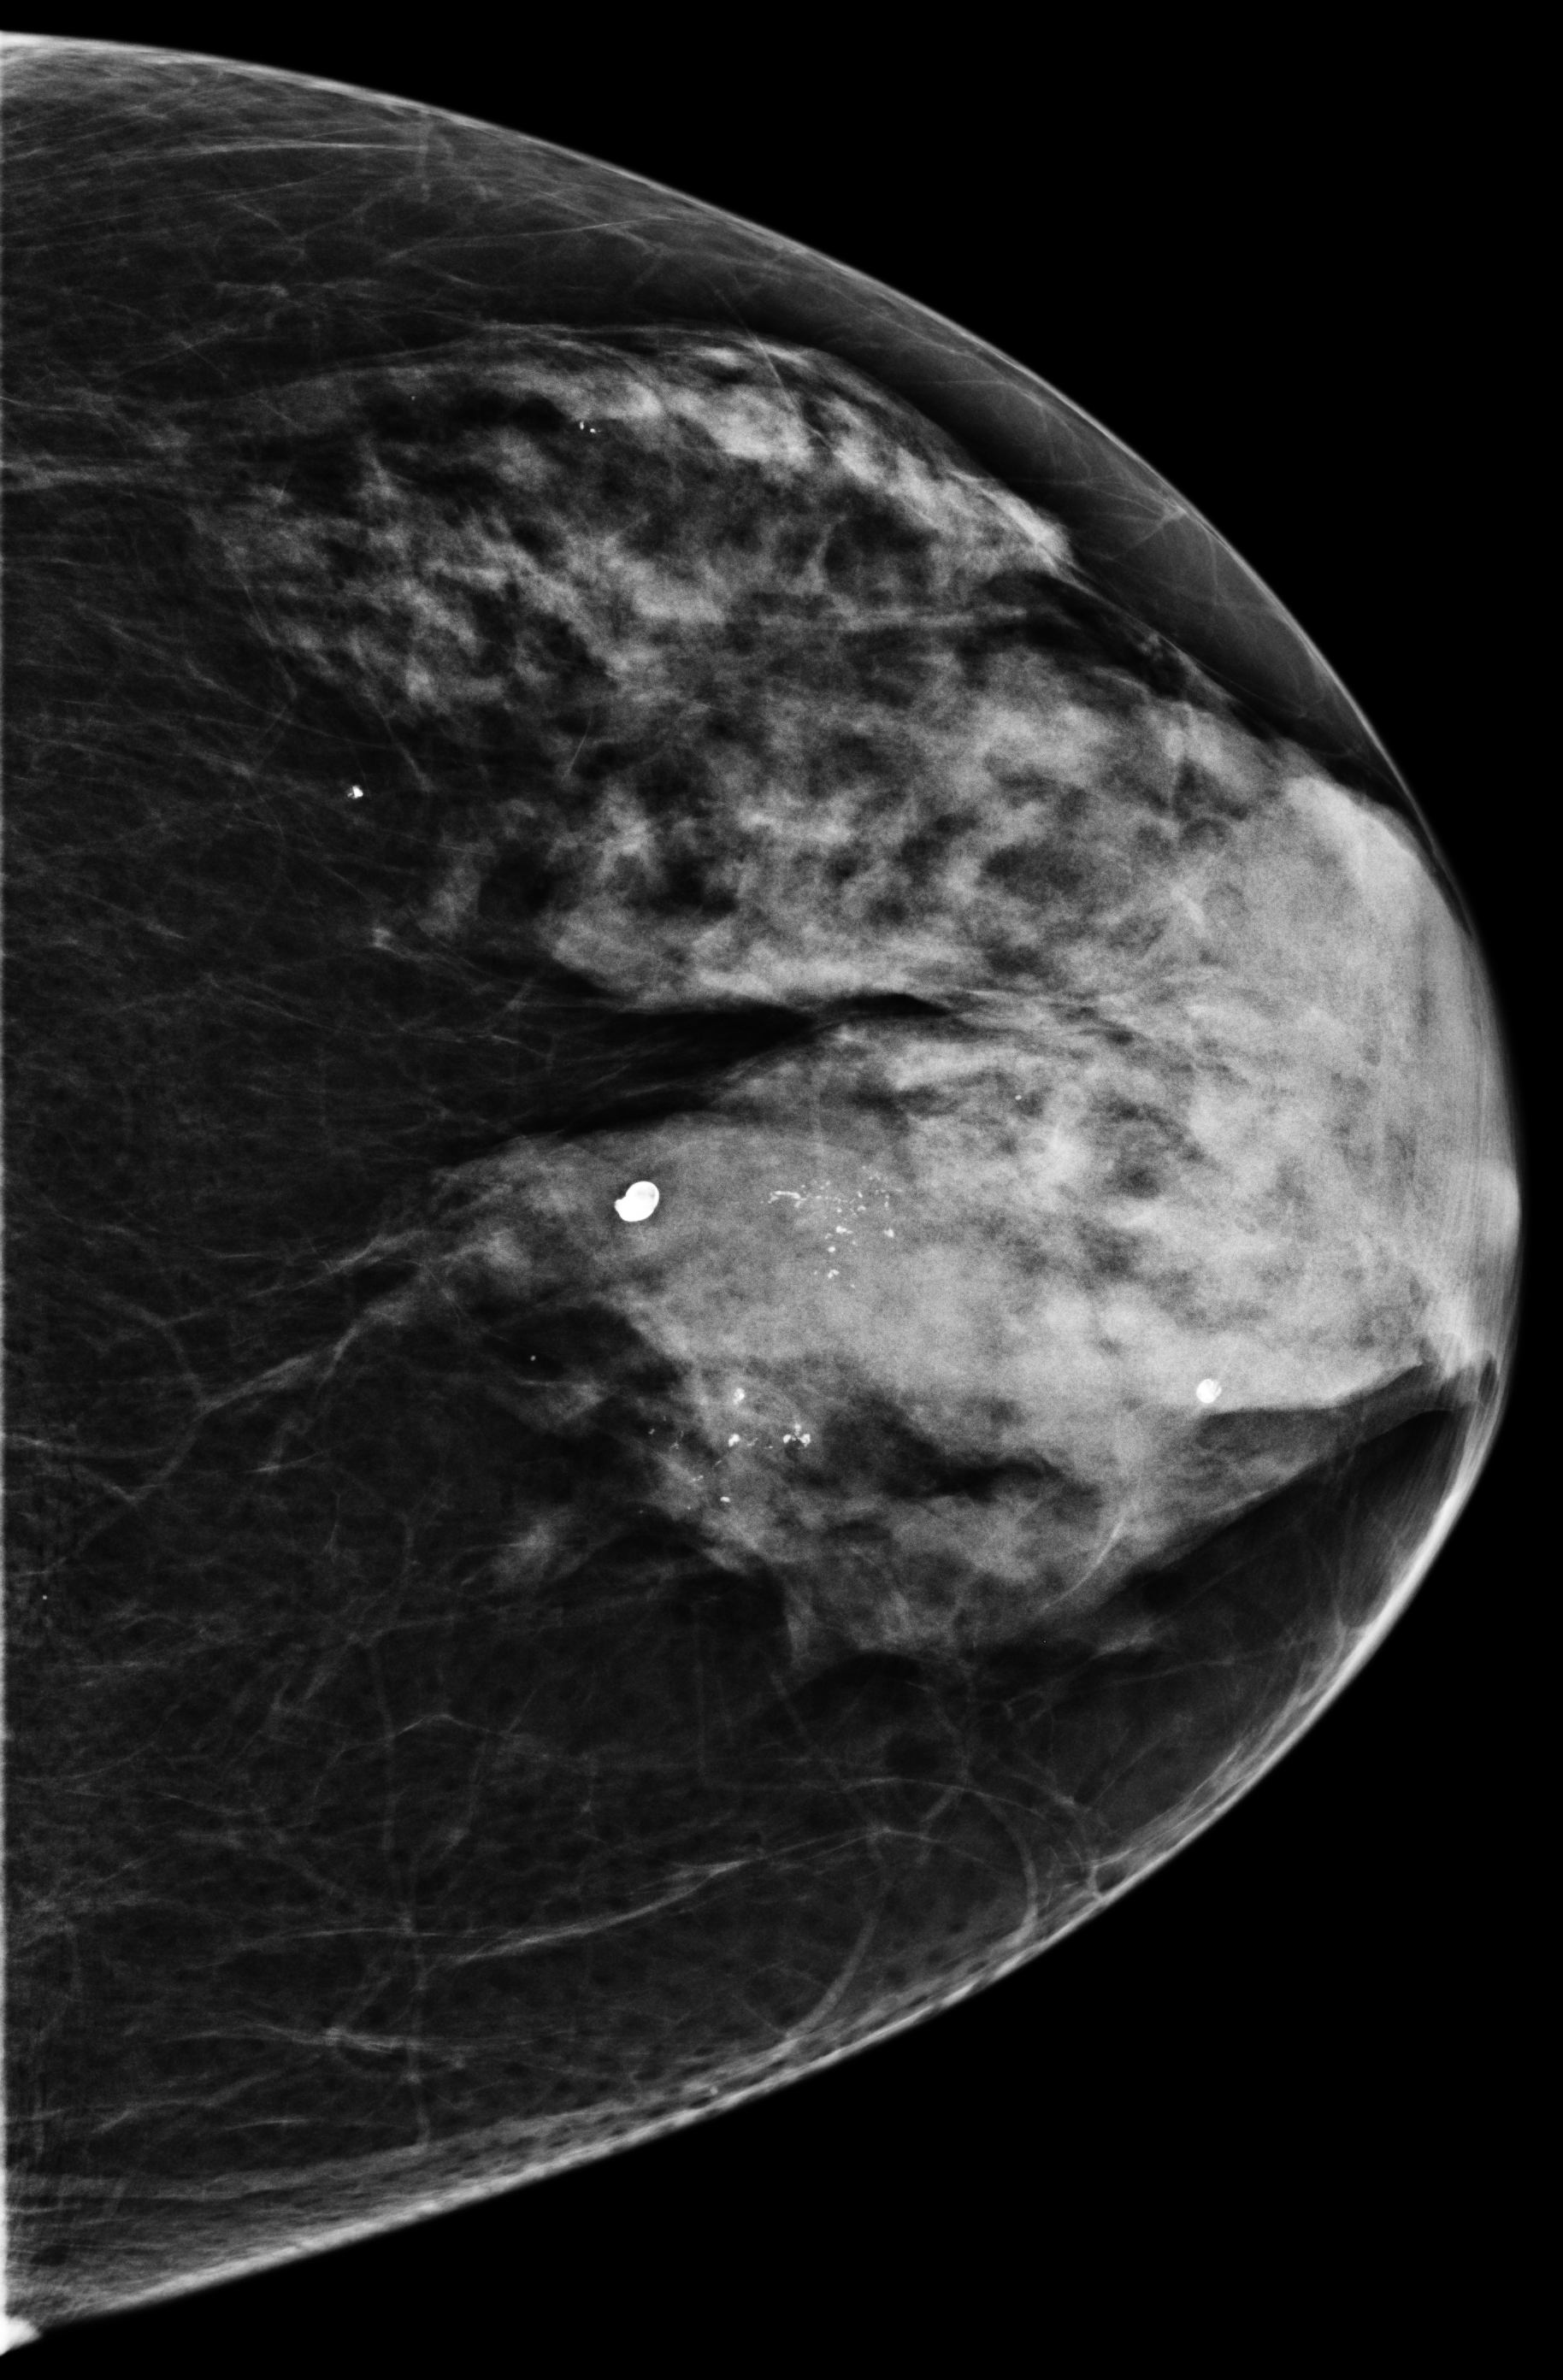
This is the craniocaudal view of the left breast.
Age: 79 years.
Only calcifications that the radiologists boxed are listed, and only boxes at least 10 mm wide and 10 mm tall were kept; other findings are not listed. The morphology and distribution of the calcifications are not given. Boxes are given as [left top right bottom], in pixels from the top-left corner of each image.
Marked calcifications in image 1: [658 1371 819 1530]; [761 1153 896 1298]
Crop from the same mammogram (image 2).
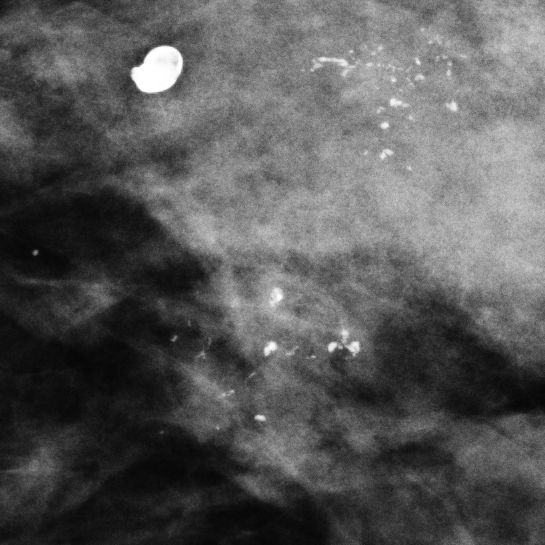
Marked calcifications in image 2: [181 268 370 454]; [302 13 460 182]